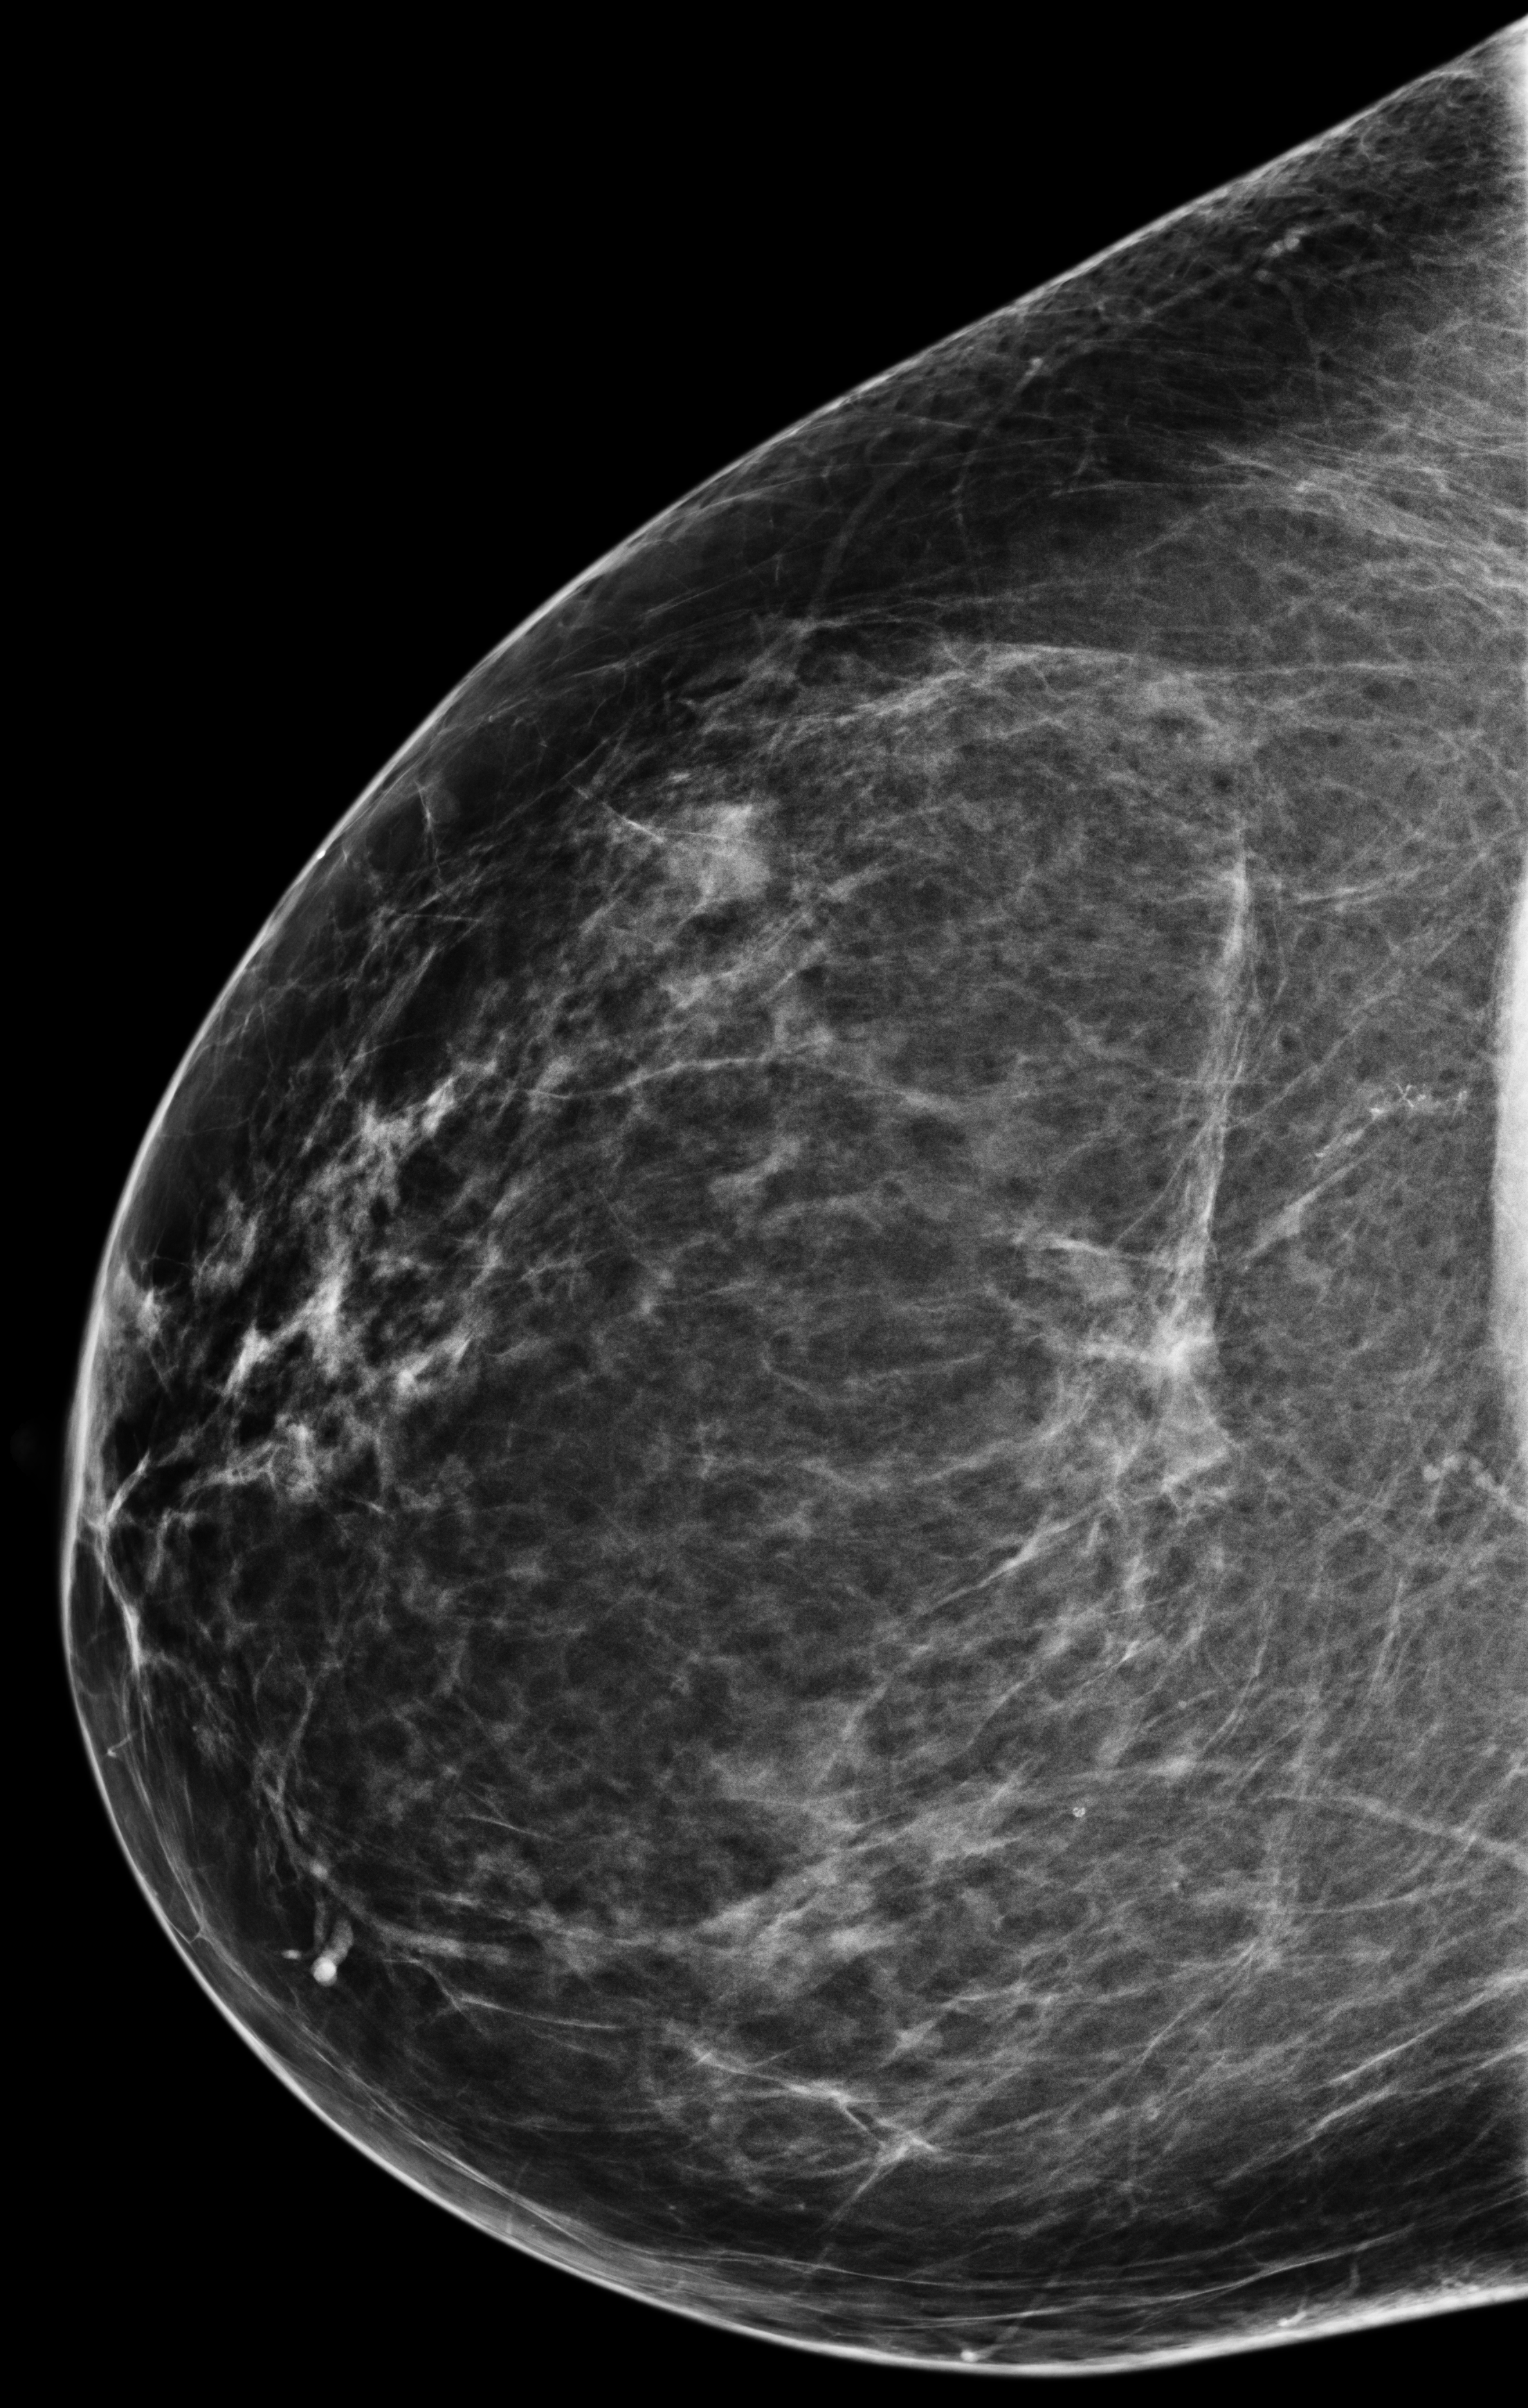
Examination: mammography. Right breast, craniocaudal view.
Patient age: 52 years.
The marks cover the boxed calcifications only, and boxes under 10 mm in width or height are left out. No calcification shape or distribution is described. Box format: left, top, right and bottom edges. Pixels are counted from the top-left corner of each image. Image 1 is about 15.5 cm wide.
Calcifications are marked in image 1 (one box): {"left": 1293, "top": 1066, "right": 1486, "bottom": 1176}.
The box measures about 19 x 11 mm (width x height).
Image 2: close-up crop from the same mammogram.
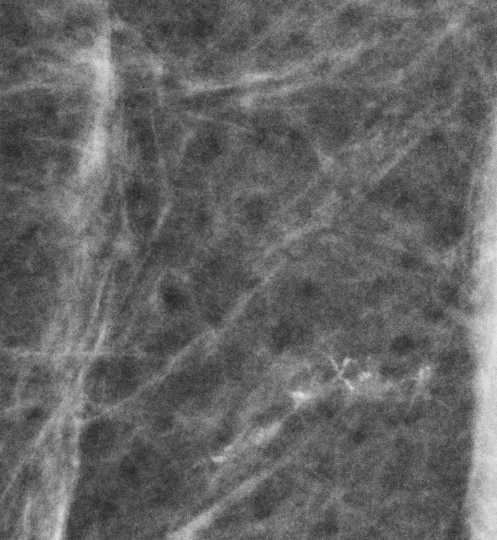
In image 2, the box around the marked calcifications lies at {"left": 180, "top": 331, "right": 458, "bottom": 489}.